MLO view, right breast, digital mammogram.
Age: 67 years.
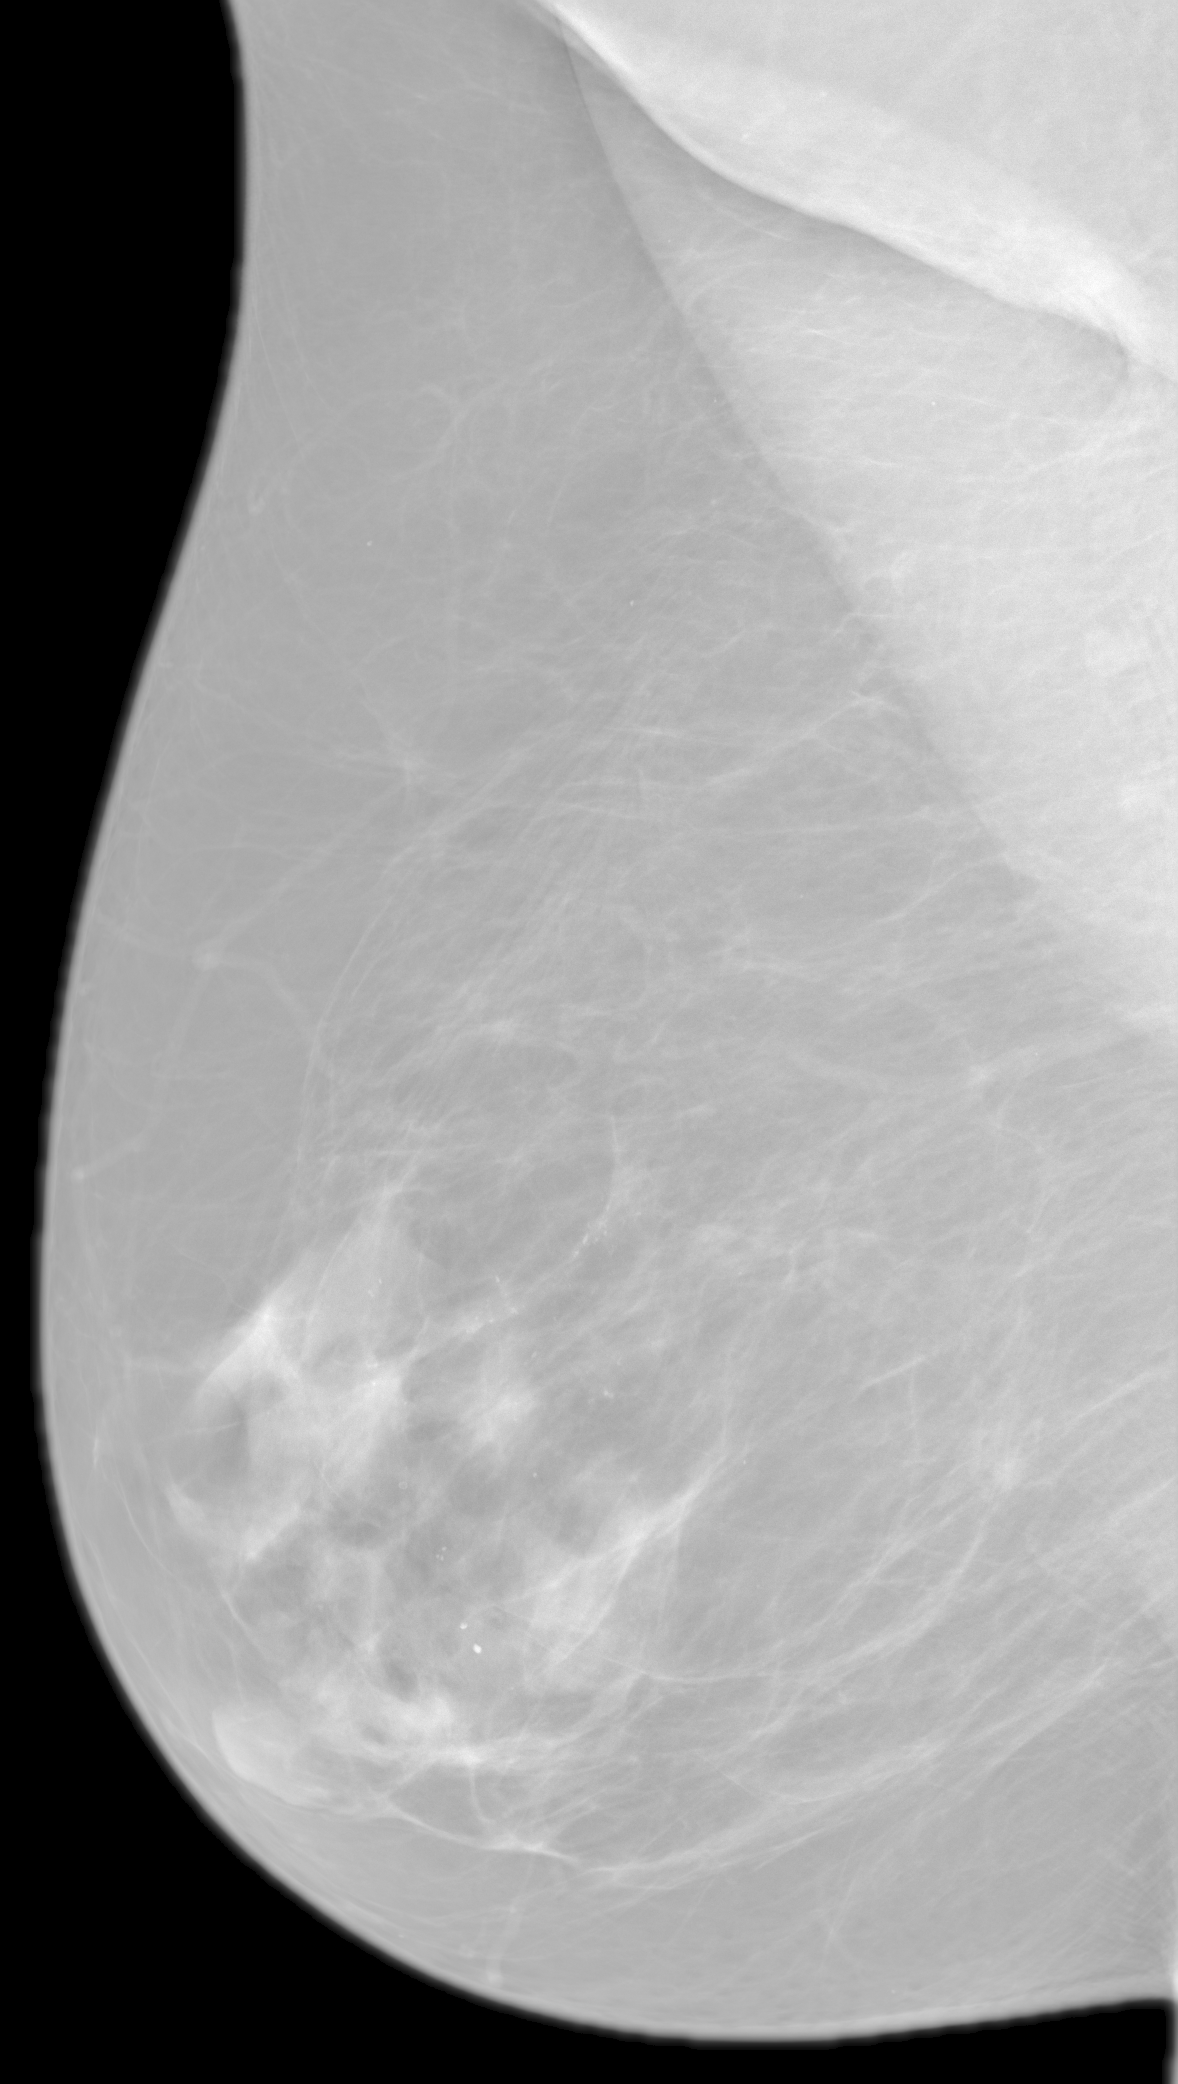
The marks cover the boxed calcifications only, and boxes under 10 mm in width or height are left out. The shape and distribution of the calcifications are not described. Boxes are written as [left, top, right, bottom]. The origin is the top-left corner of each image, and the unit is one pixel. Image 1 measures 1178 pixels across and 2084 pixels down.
In image 1, one box marks microcalcifications, at [300, 1081, 716, 1605].
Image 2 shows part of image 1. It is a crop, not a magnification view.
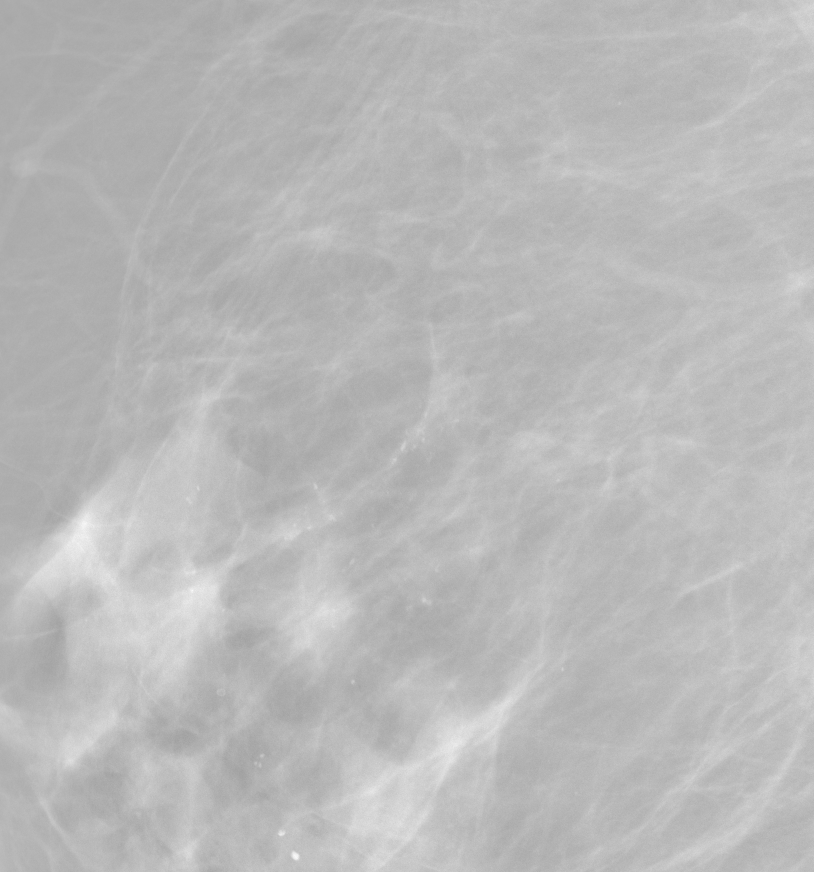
The radiologists marked microcalcifications in image 2: [118, 288, 534, 812].